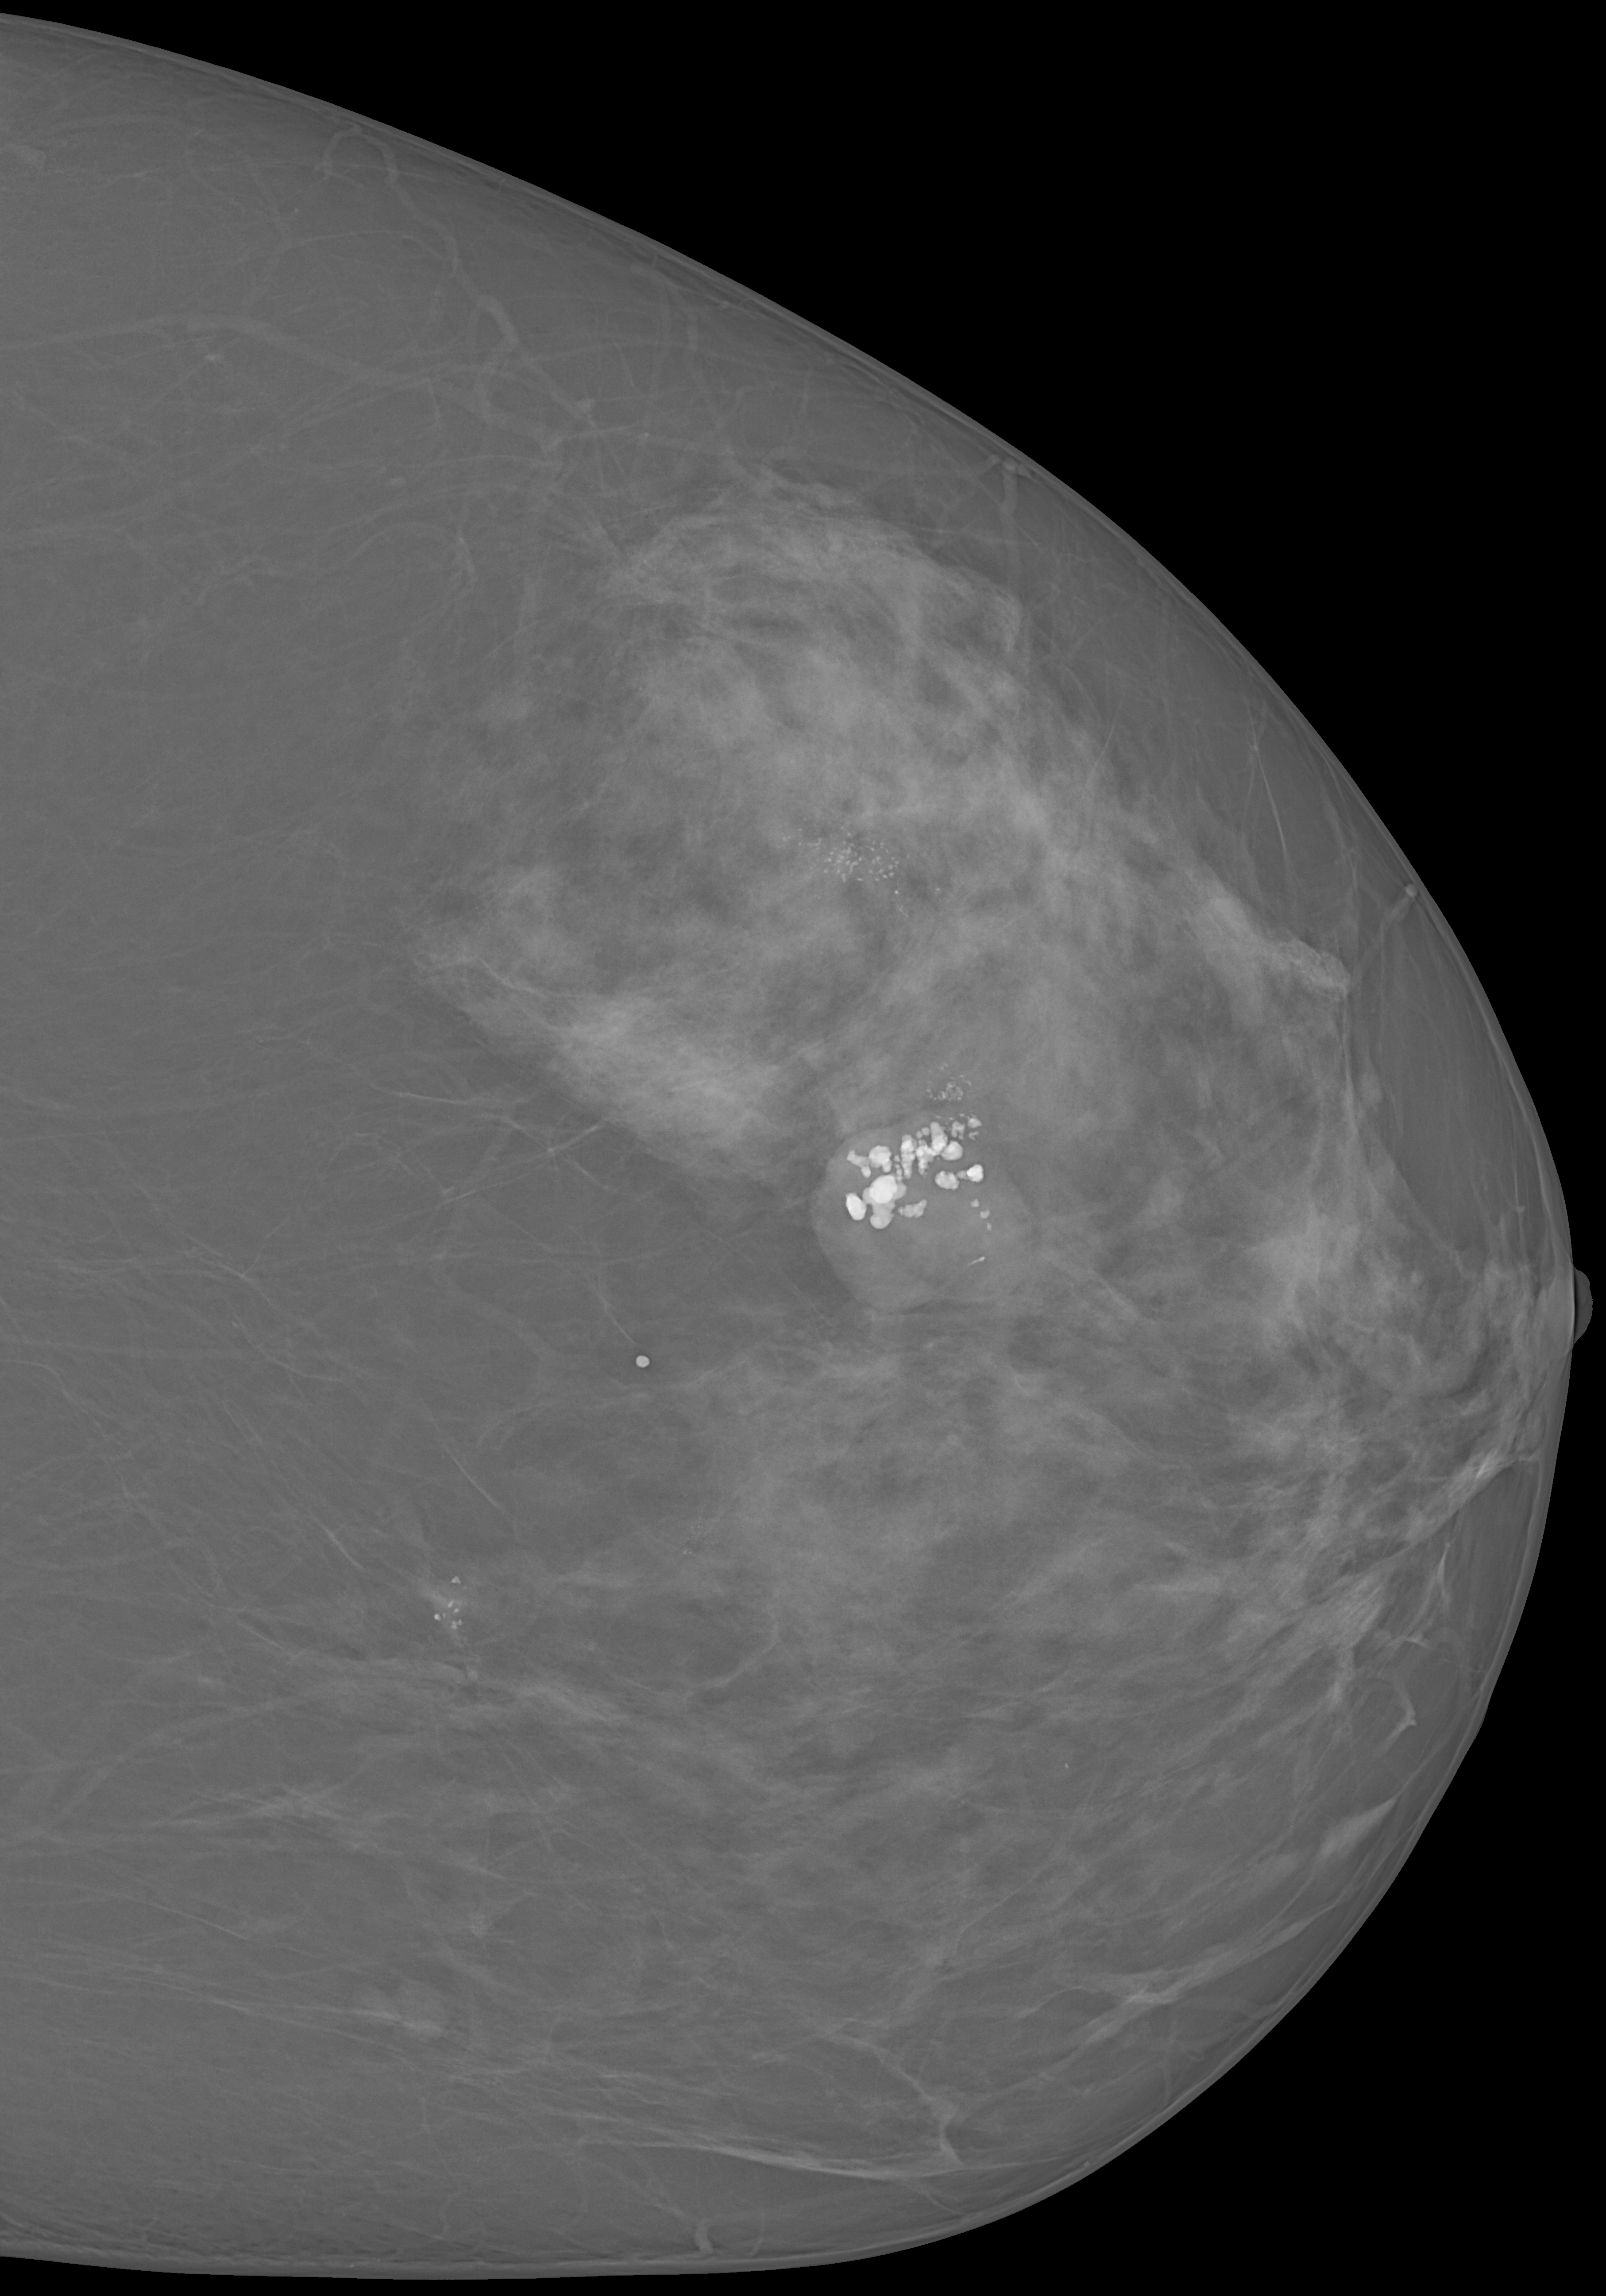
Digital mammography, left breast, craniocaudal projection.
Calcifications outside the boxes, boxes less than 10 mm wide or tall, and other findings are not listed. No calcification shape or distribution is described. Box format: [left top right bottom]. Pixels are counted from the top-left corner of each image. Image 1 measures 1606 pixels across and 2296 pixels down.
Calcifications are marked in image 1 (one box): [776 806 943 924].
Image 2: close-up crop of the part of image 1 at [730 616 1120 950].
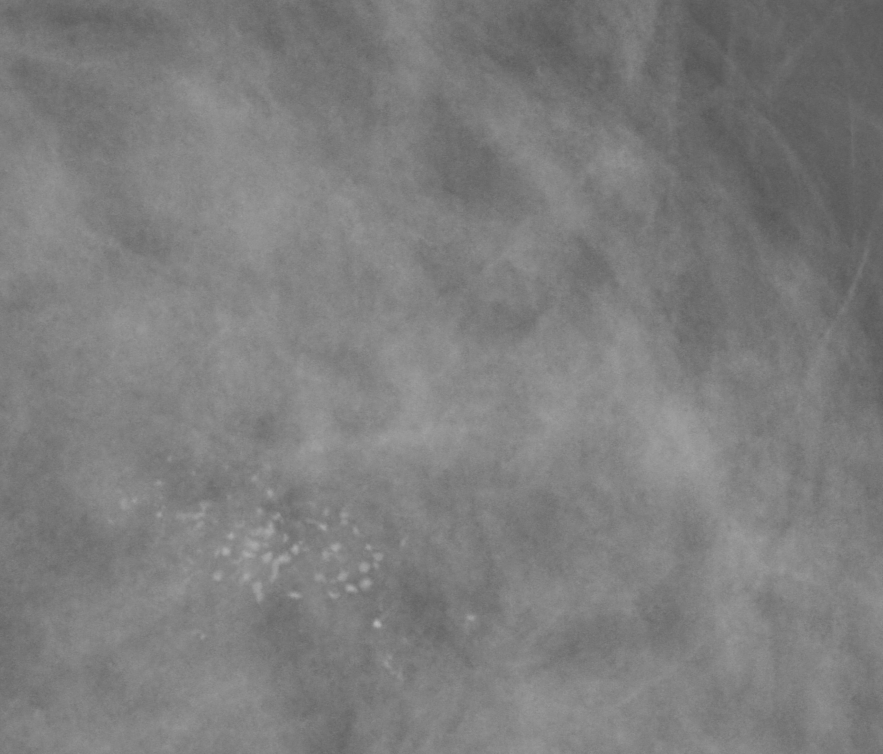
The marked calcifications lie within [104 429 483 695] in image 2.